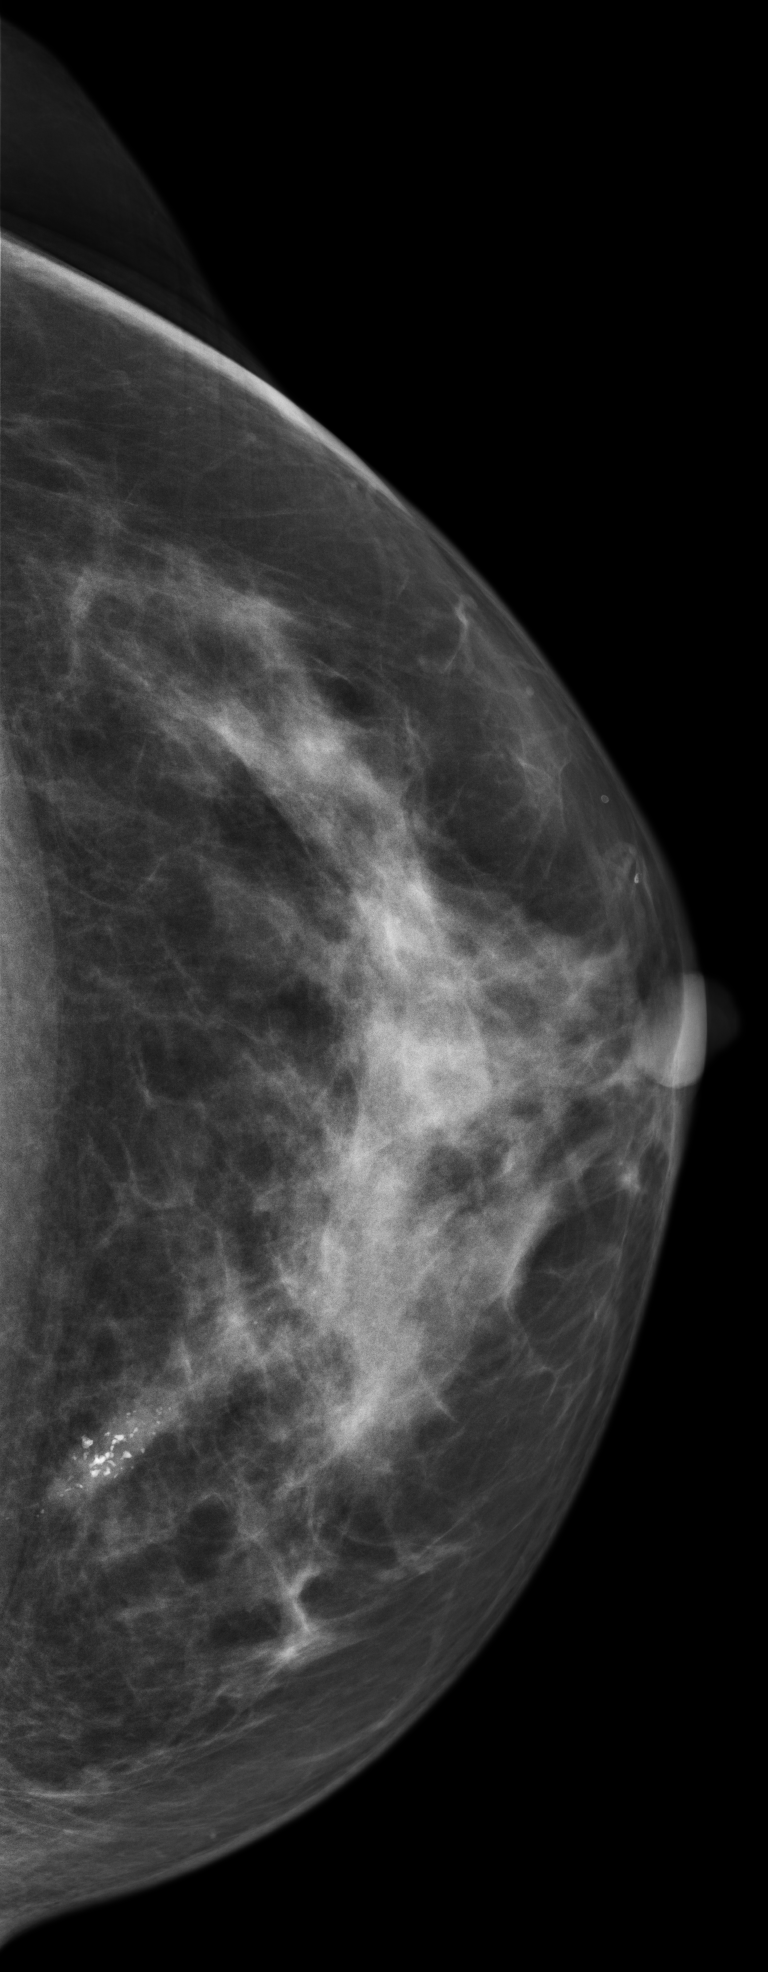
This is the CC view of the left breast.
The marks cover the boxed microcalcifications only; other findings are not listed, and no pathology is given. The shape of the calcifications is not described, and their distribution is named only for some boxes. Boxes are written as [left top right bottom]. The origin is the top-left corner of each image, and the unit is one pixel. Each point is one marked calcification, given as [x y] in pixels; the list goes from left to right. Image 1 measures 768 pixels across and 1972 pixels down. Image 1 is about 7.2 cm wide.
Microcalcifications are marked in image 1 (one box): [6 1375 202 1543].
The box measures about 18 x 16 mm (width x height).
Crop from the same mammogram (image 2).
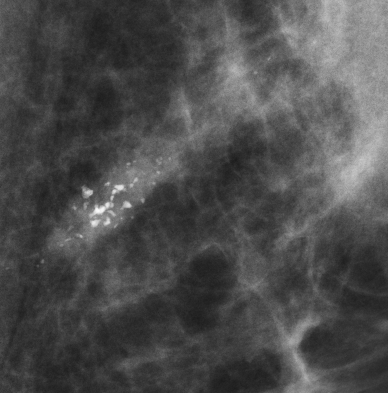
The radiologists marked microcalcifications in image 2: [6 125 202 293].
27 individual microcalcifications are marked in image 2: [38 266], [42 261], [61 244], [74 207], [81 236], [85 205], [88 192], [94 222], [97 210], [107 183], [107 204], [107 222], [112 197], [113 214], [114 191], [120 187], [128 163], [128 205], [131 185], [132 217], [135 161], [135 180], [142 200], [153 183], [158 172], [159 162], [169 158].